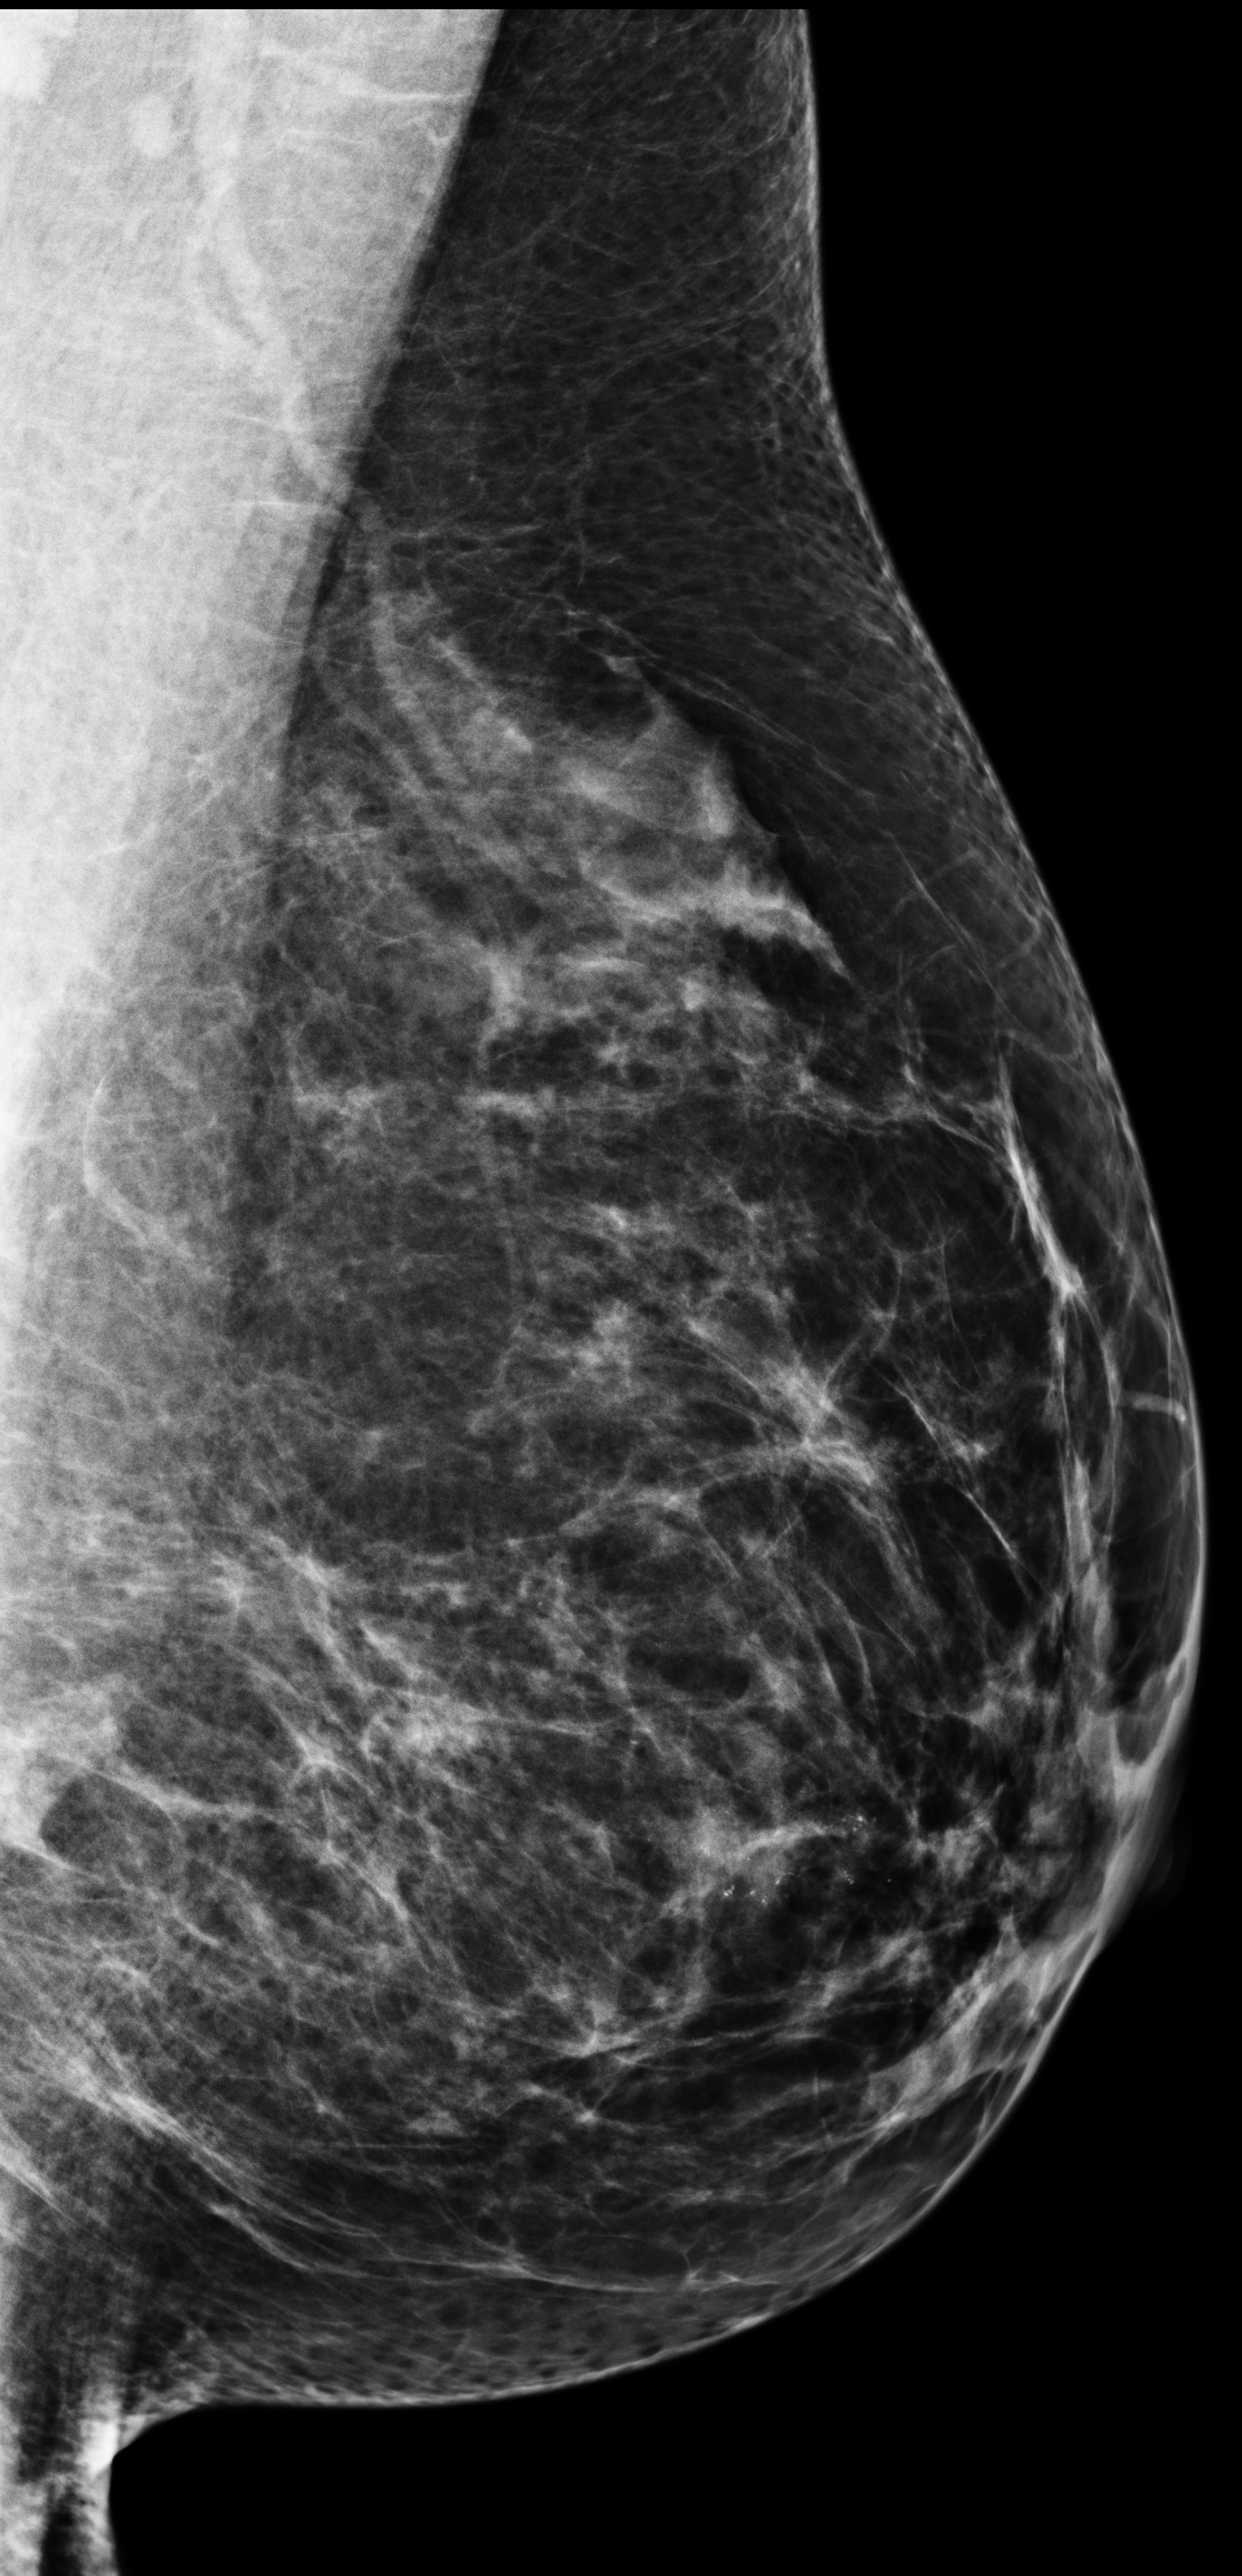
This is the MLO view of the left breast.
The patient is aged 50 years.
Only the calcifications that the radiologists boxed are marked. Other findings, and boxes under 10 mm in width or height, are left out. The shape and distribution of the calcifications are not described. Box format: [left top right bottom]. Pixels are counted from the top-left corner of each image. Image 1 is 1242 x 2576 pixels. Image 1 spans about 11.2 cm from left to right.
In image 1, one box marks microcalcifications, at [627 1715 943 2031].
The box measures about 29 x 29 mm (width x height).
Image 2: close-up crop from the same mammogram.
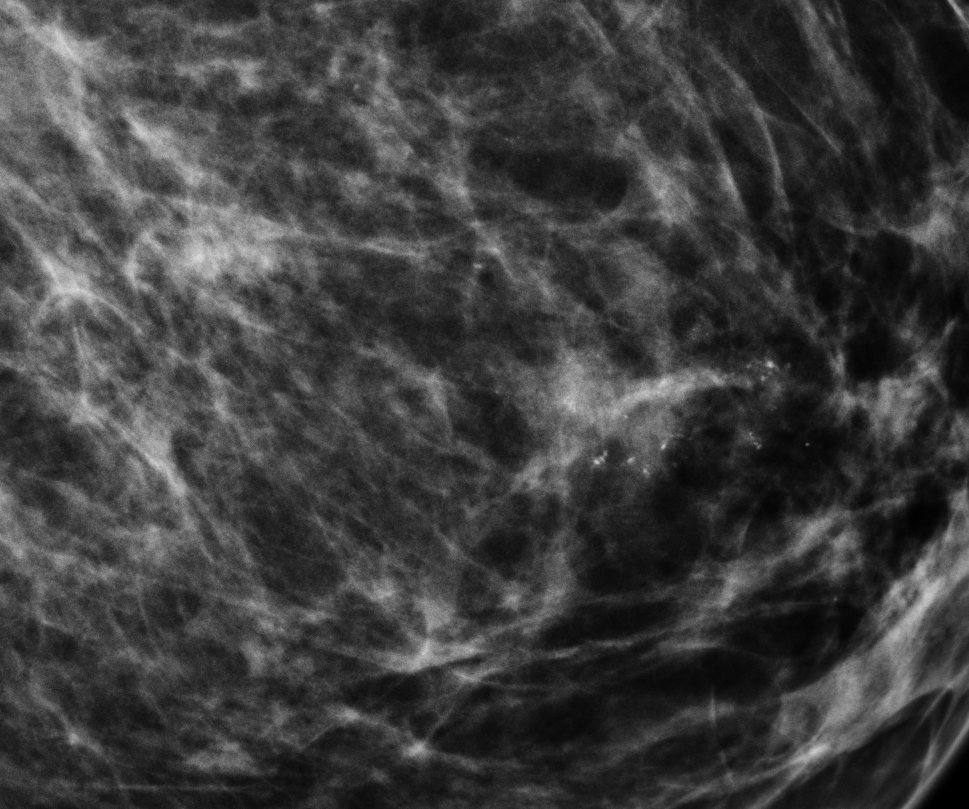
Microcalcifications are marked in image 2 (one box): [469 231 877 639].